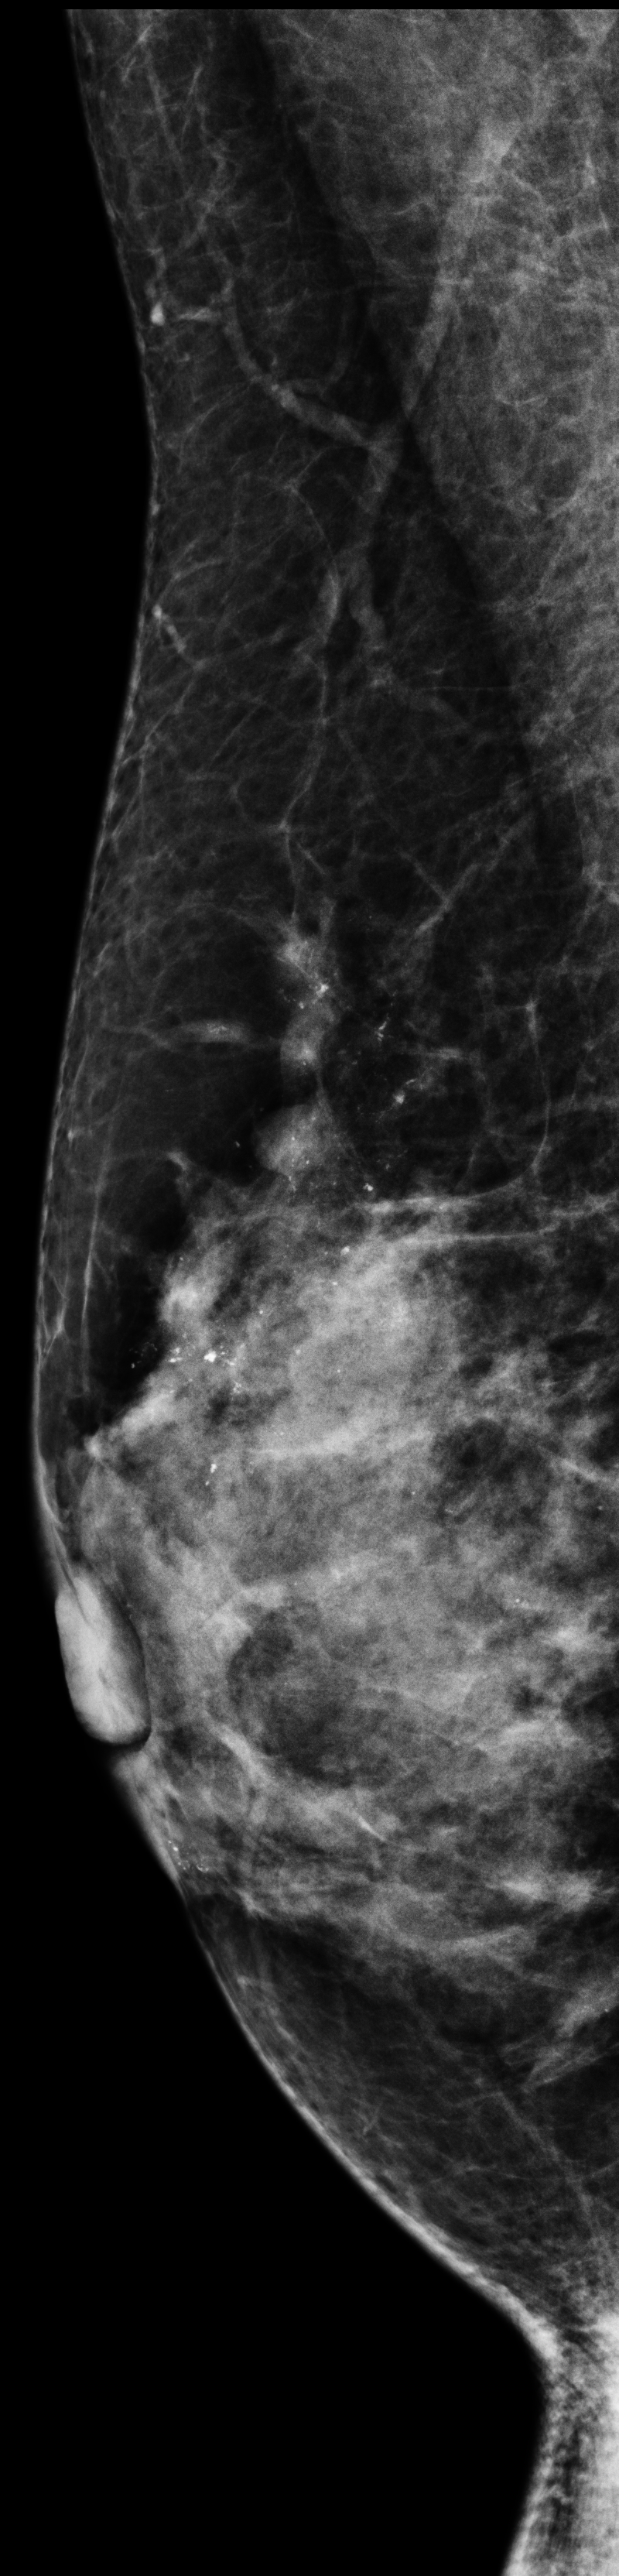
Mammogram of the right breast, MLO view.
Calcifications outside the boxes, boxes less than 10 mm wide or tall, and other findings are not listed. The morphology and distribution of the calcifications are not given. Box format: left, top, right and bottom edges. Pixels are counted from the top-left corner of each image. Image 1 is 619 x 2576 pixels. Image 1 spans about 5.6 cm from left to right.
{"image": 1, "finding": "microcalcifications", "boxes": [{"left": 124, "top": 923, "right": 412, "bottom": 1478}], "box_sizes": ["26 x 50 mm"]}
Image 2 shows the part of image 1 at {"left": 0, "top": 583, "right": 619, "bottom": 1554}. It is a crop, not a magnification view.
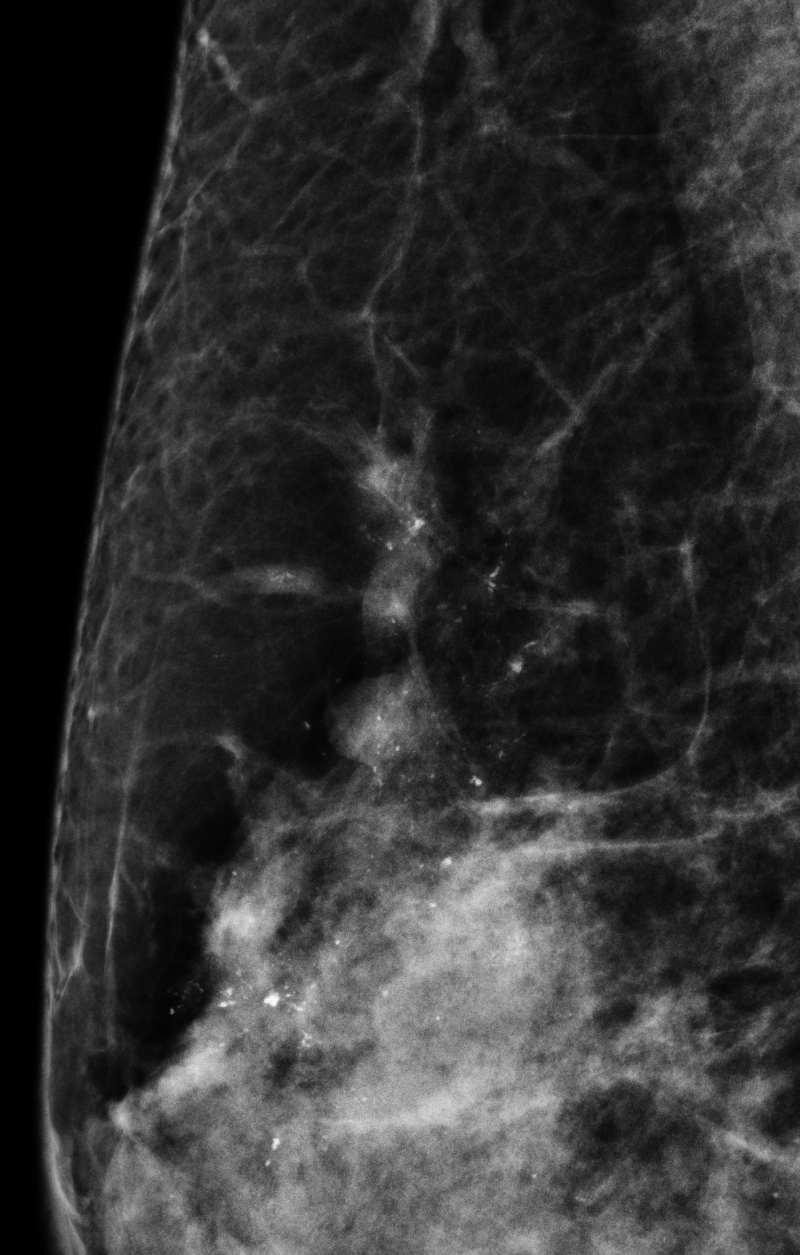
{"image": 2, "finding": "microcalcifications", "boxes": [{"left": 160, "top": 439, "right": 533, "bottom": 1157}]}